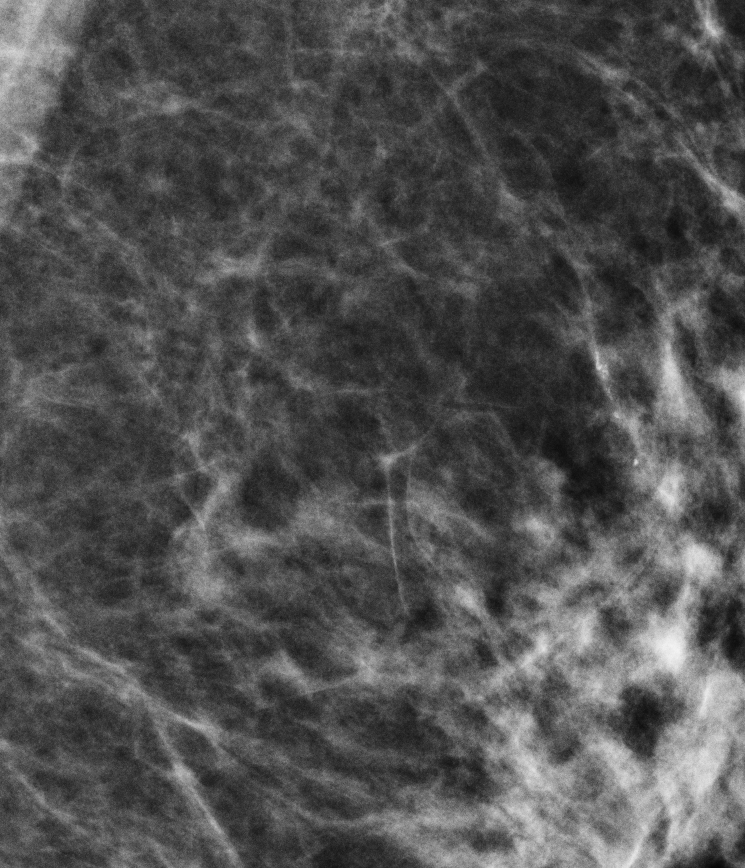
Close-up crop from a mammogram.
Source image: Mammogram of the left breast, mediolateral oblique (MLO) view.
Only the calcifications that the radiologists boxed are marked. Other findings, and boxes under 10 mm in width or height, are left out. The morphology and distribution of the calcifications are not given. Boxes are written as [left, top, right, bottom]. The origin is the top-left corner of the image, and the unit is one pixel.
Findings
Microcalcifications are marked (one box): [555, 290, 710, 494].